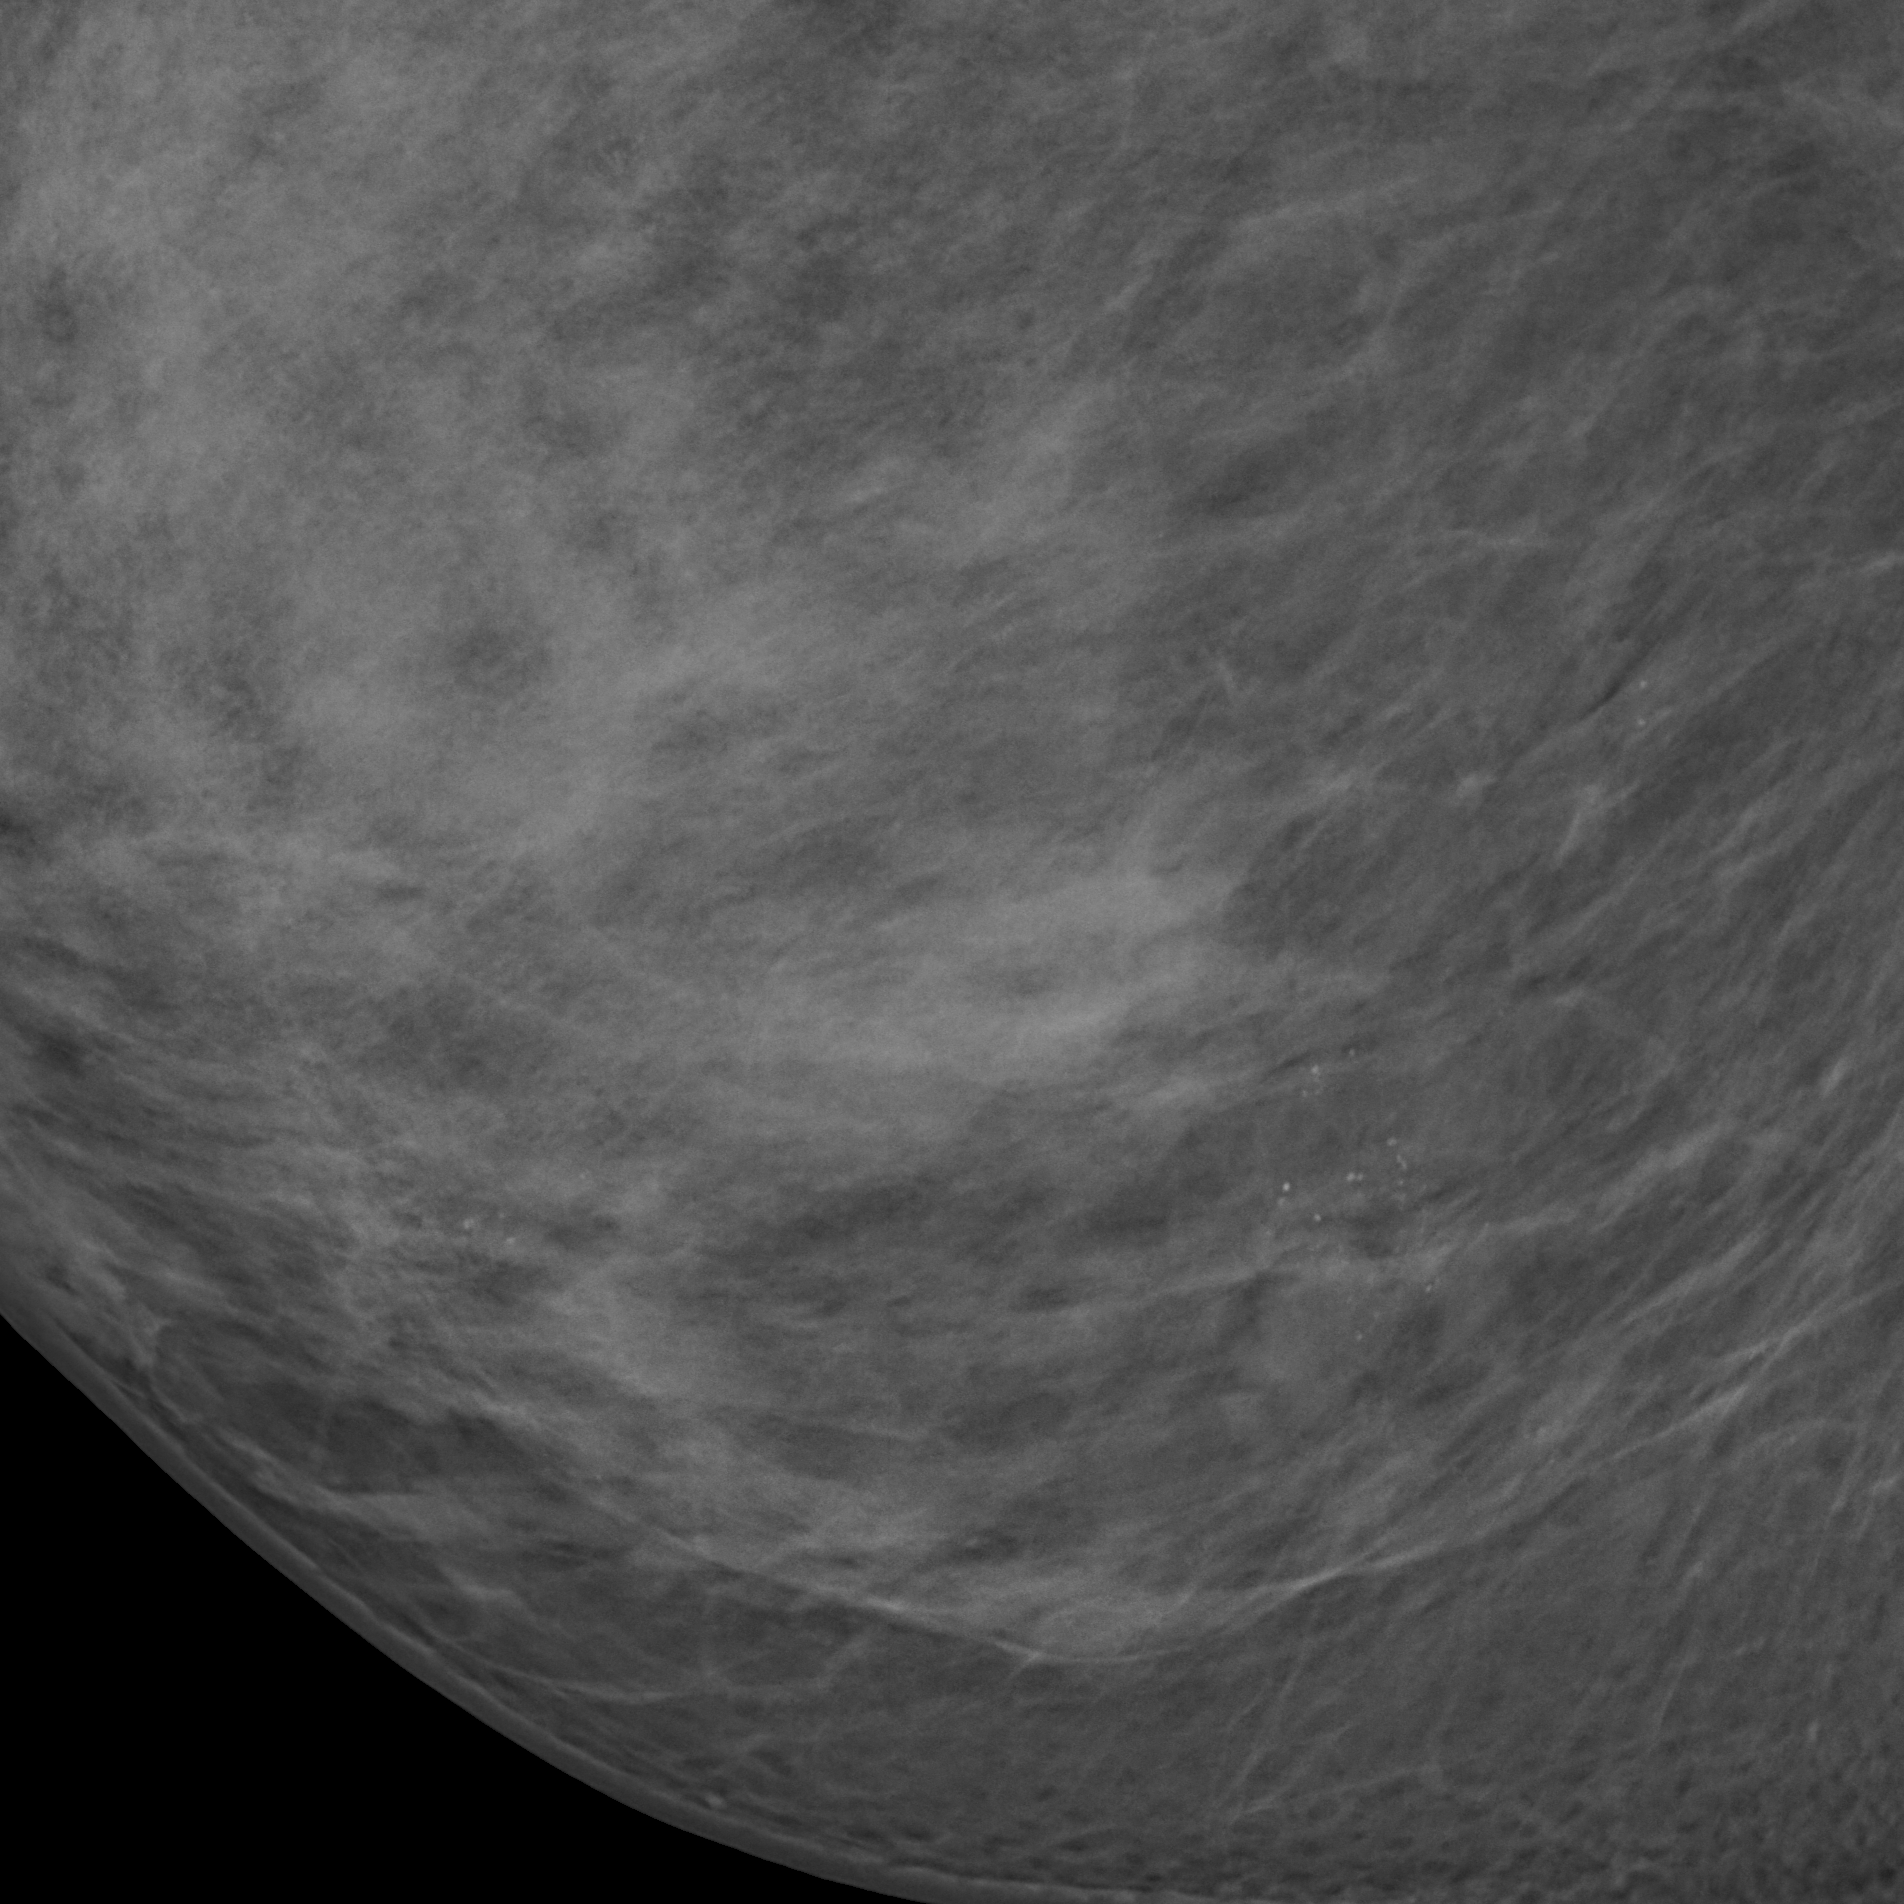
Close-up crop from a mammogram.
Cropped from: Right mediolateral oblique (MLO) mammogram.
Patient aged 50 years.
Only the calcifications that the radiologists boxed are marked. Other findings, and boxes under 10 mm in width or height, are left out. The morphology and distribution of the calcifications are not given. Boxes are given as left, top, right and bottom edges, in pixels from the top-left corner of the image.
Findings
In the image, one box marks microcalcifications, at (left=360, top=647, right=1666, bottom=1360).